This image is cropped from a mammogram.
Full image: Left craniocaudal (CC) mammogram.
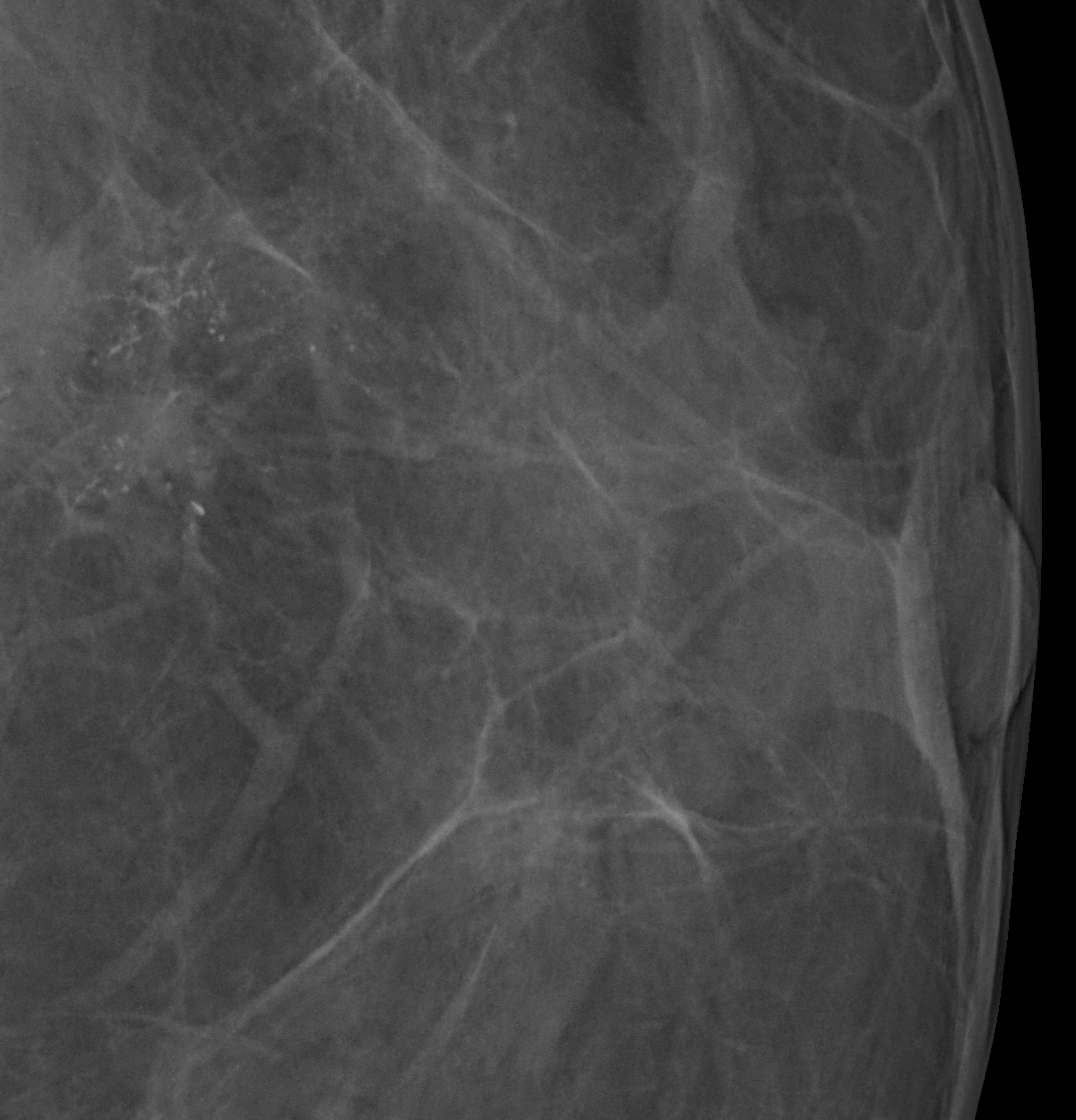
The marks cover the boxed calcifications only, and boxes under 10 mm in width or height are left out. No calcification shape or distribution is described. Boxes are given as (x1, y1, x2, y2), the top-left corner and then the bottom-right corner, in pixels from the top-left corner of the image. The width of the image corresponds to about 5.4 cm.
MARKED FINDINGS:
Marked: microcalcifications, at (14, 214, 300, 538).
The box measures about 14 x 16 mm (width x height).